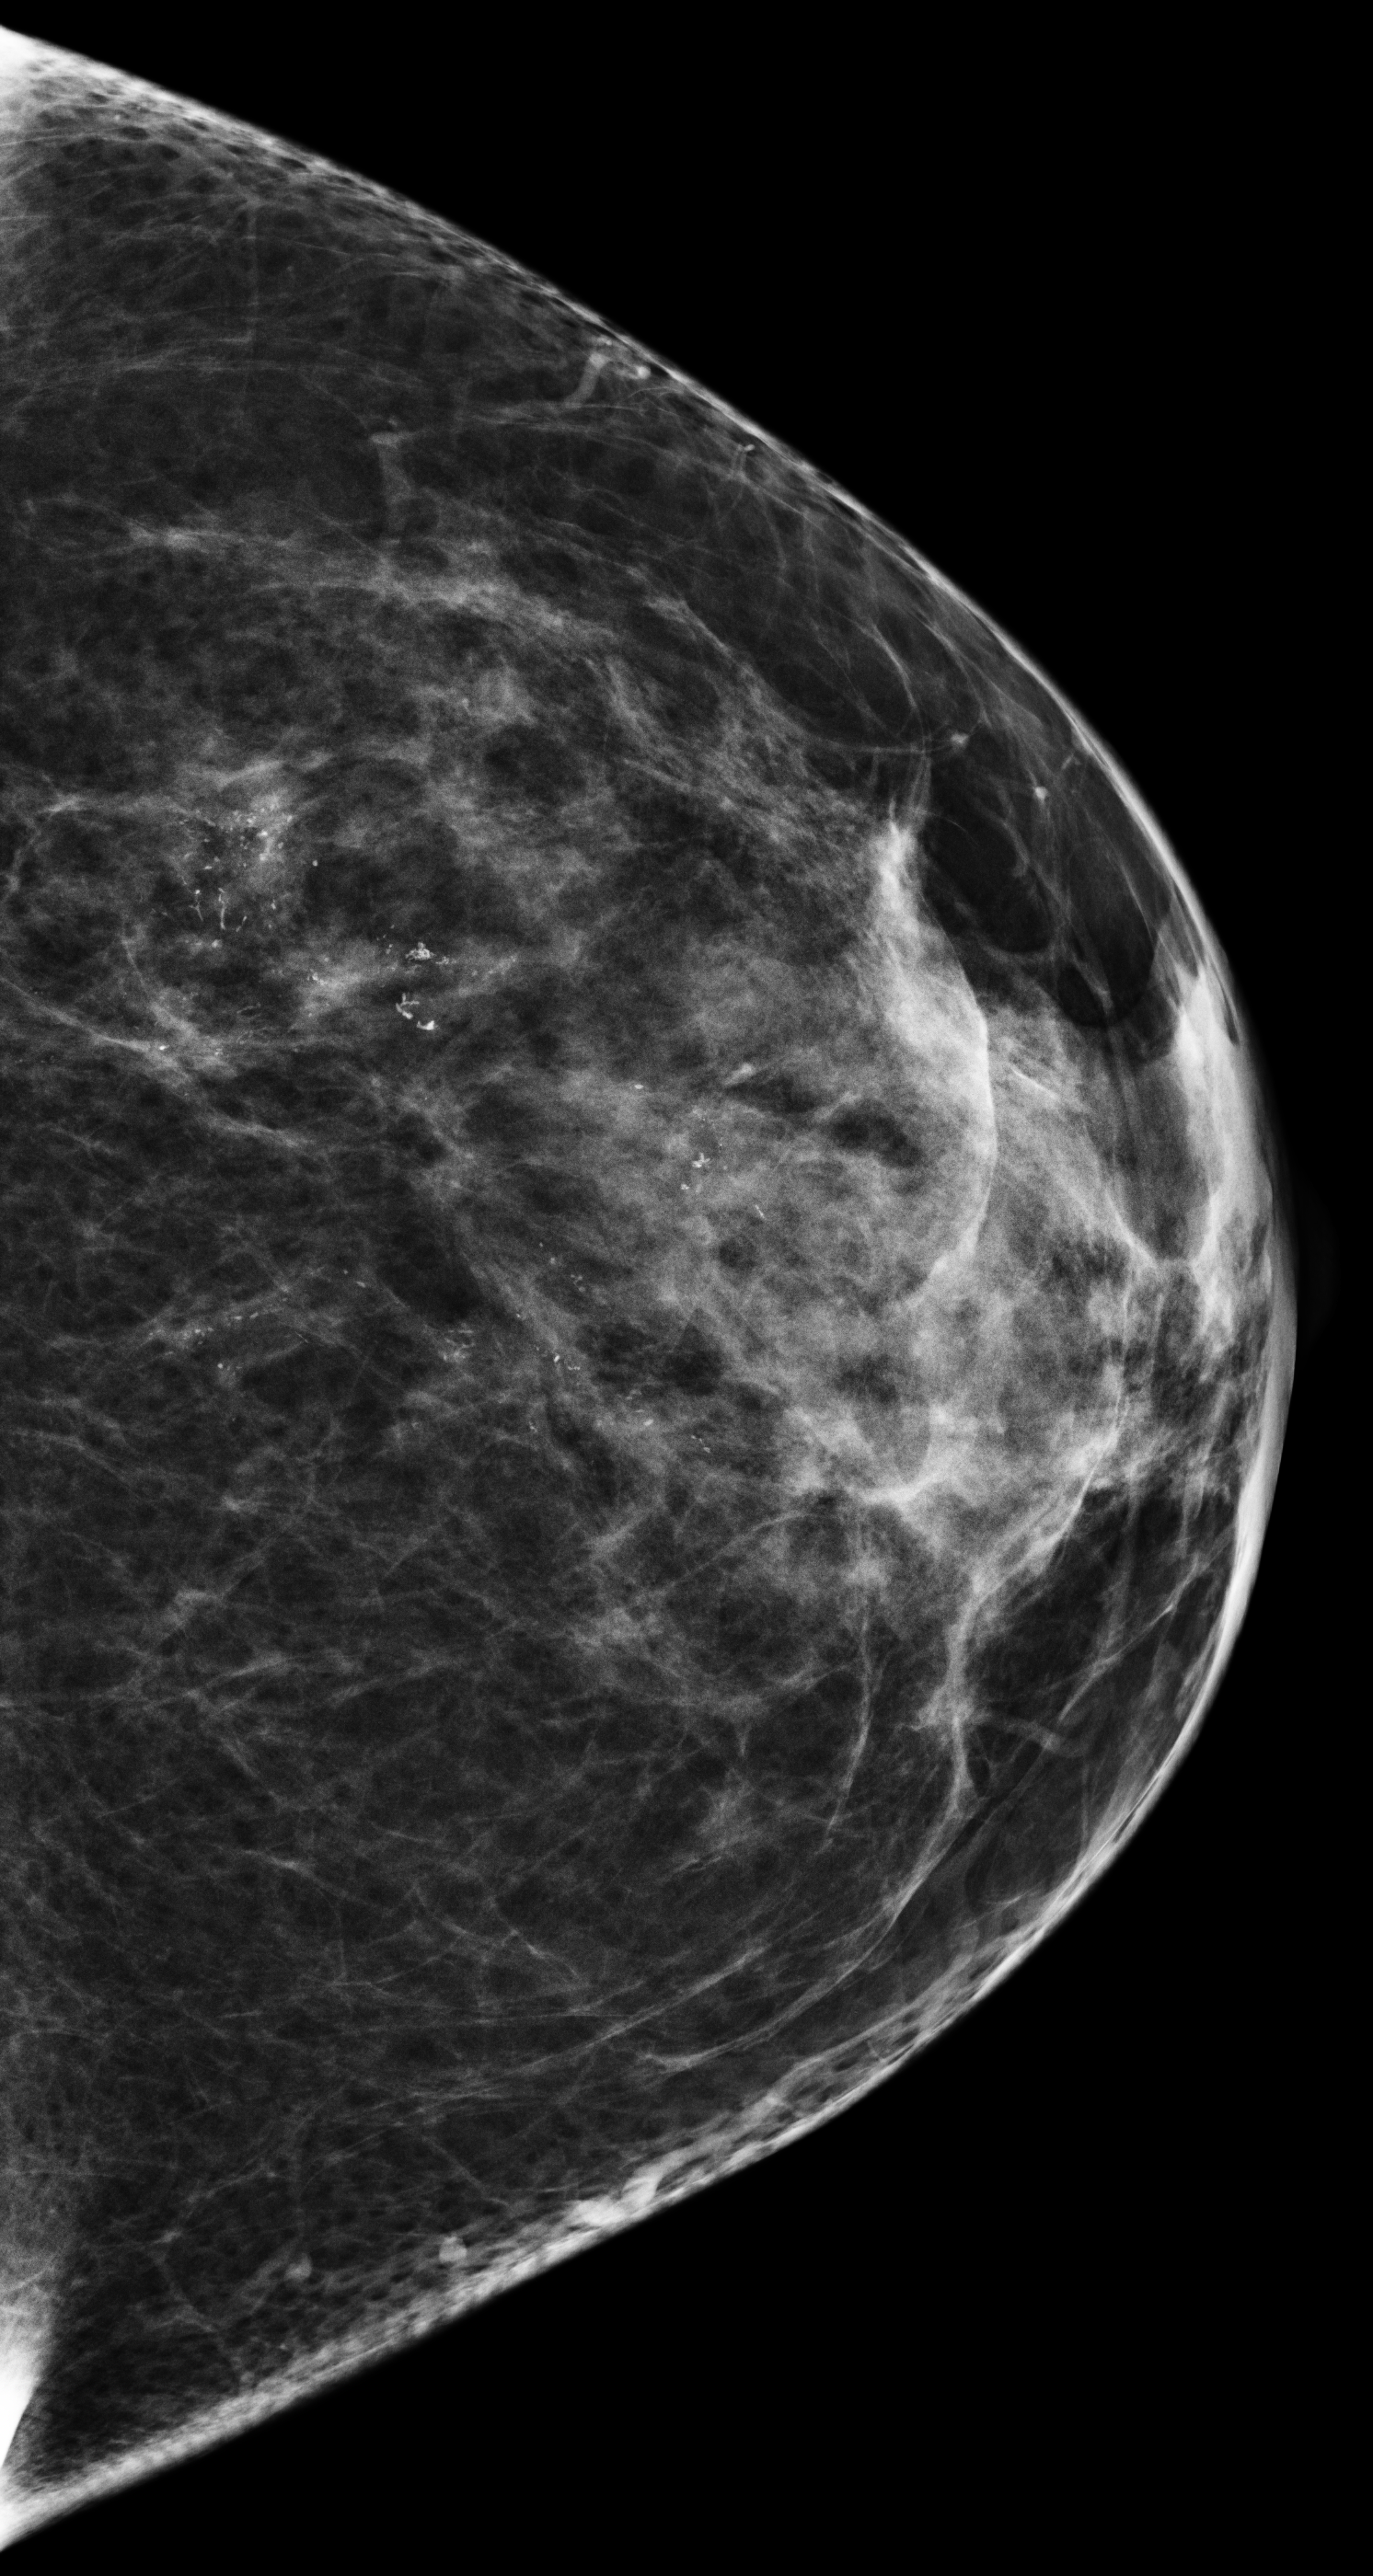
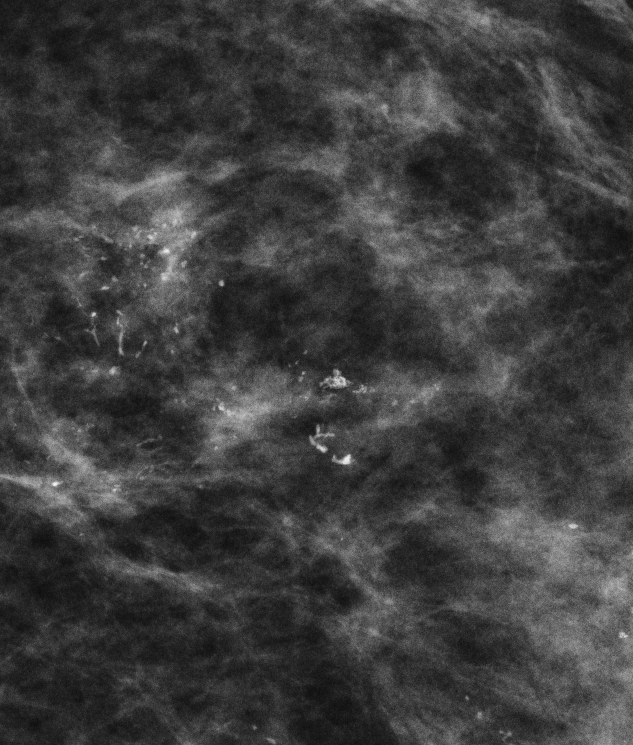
Examination: mammography. Left breast, craniocaudal (CC) view.
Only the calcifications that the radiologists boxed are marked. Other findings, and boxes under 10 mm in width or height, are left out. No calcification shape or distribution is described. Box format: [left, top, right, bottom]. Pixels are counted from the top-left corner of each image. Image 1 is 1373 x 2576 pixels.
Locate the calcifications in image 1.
Calcifications are marked in image 1 (one box): [163, 774, 492, 1058].
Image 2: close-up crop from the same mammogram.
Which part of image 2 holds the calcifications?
The marked calcifications lie within [56, 186, 414, 495] in image 2.